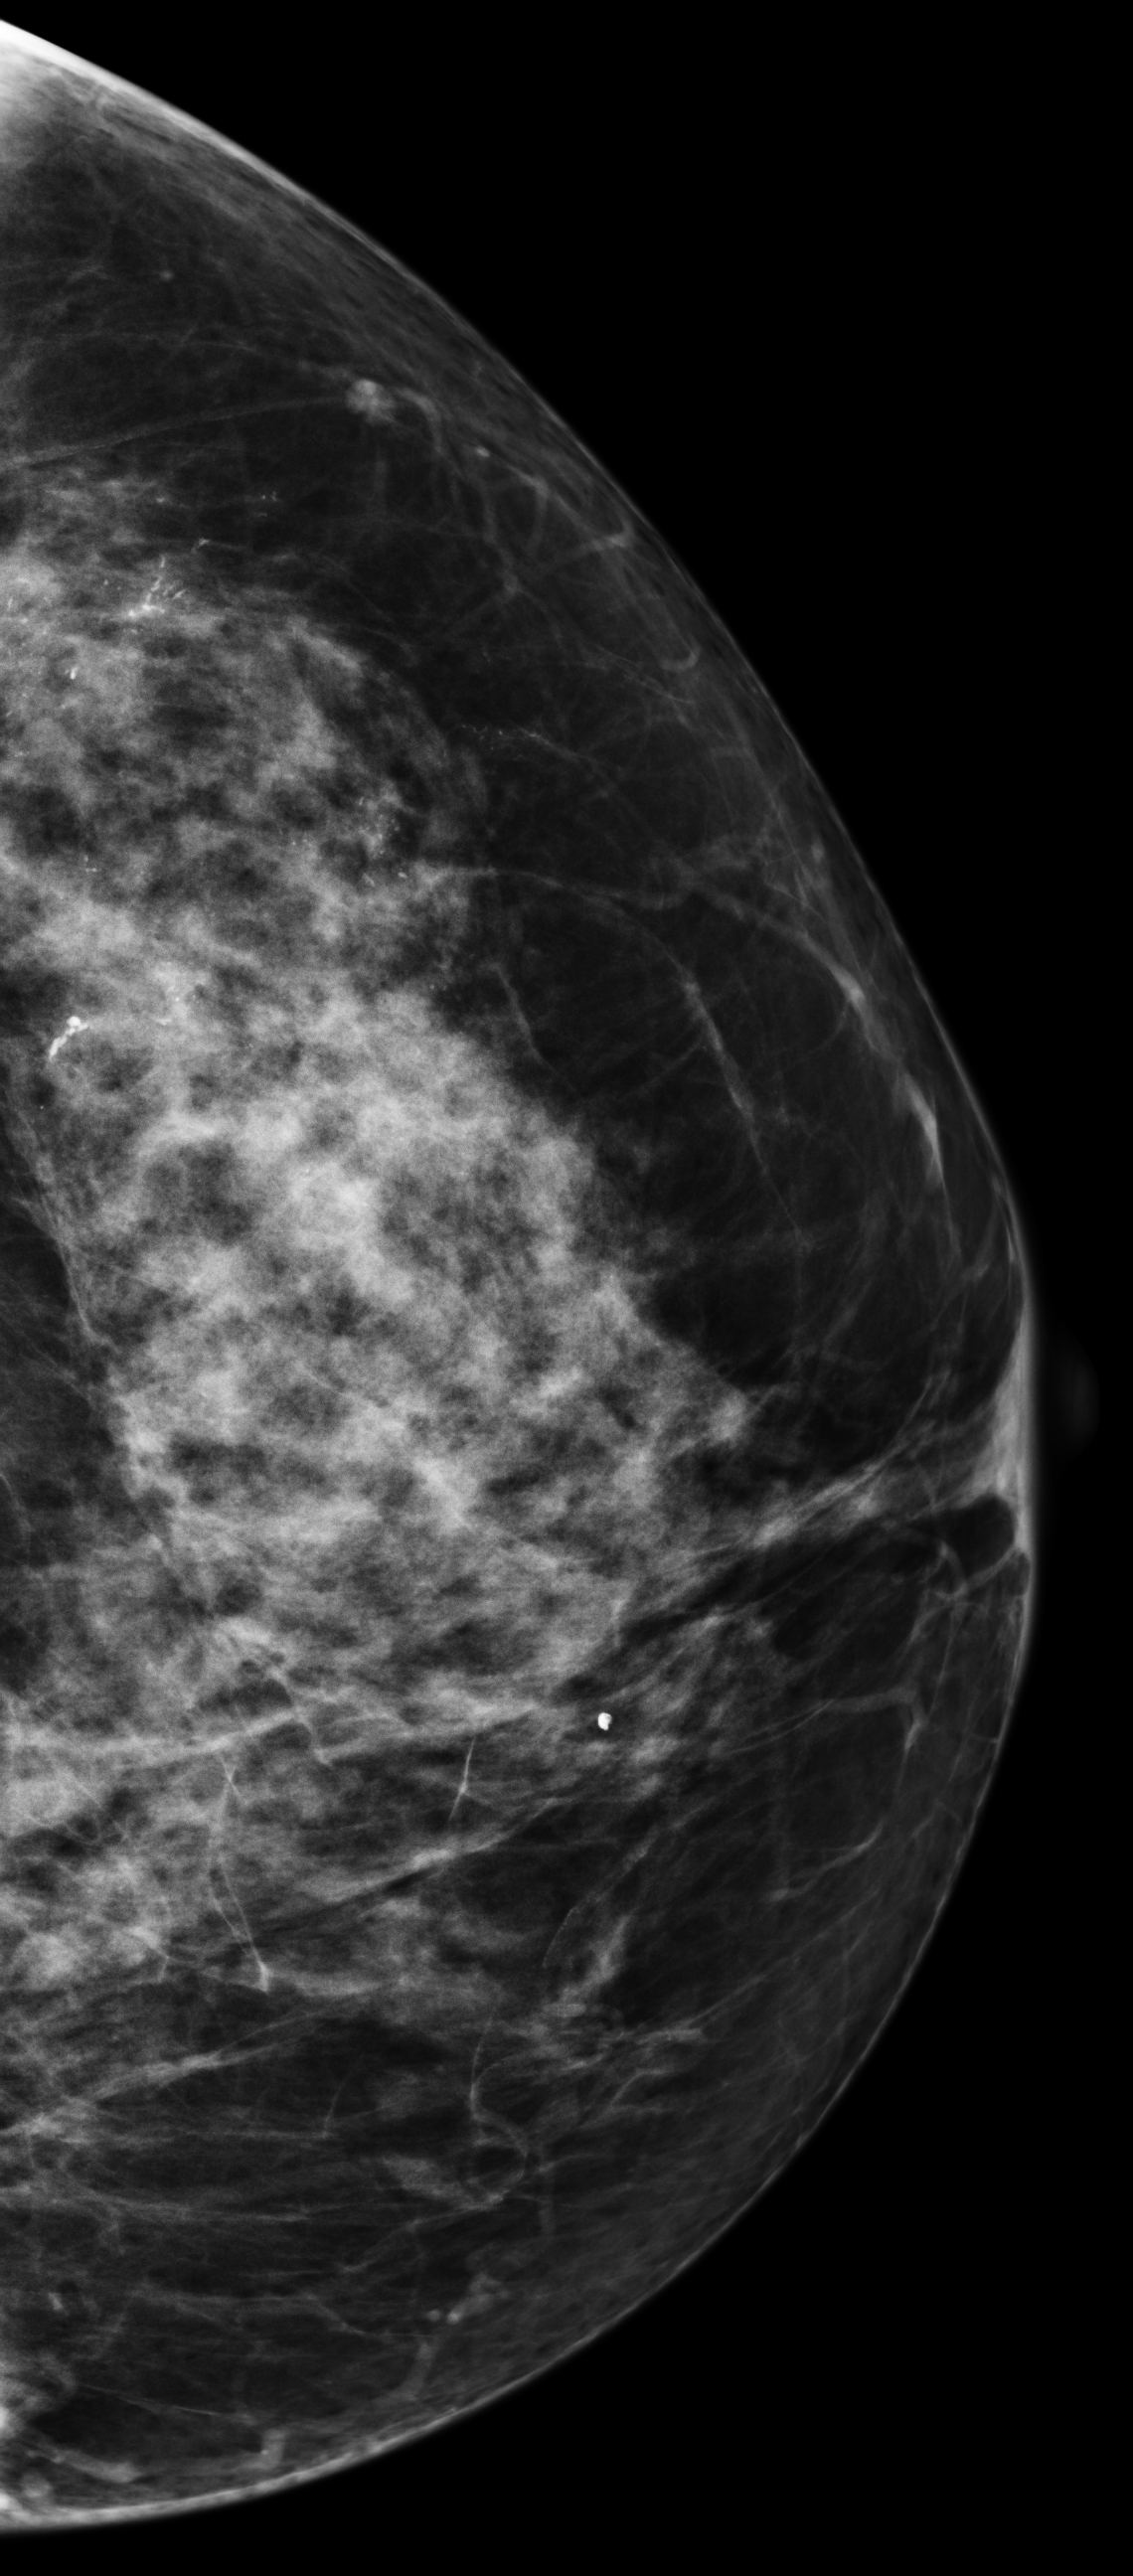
This is the craniocaudal (CC) view of the left breast.
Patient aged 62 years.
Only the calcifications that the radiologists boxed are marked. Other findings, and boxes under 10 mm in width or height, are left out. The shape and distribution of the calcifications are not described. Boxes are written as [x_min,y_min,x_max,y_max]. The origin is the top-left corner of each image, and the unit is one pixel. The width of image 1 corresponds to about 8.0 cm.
Microcalcifications are marked in image 1 (one box): [0,442,615,1095].
Size of the box: about 43 x 46 mm (width x height).
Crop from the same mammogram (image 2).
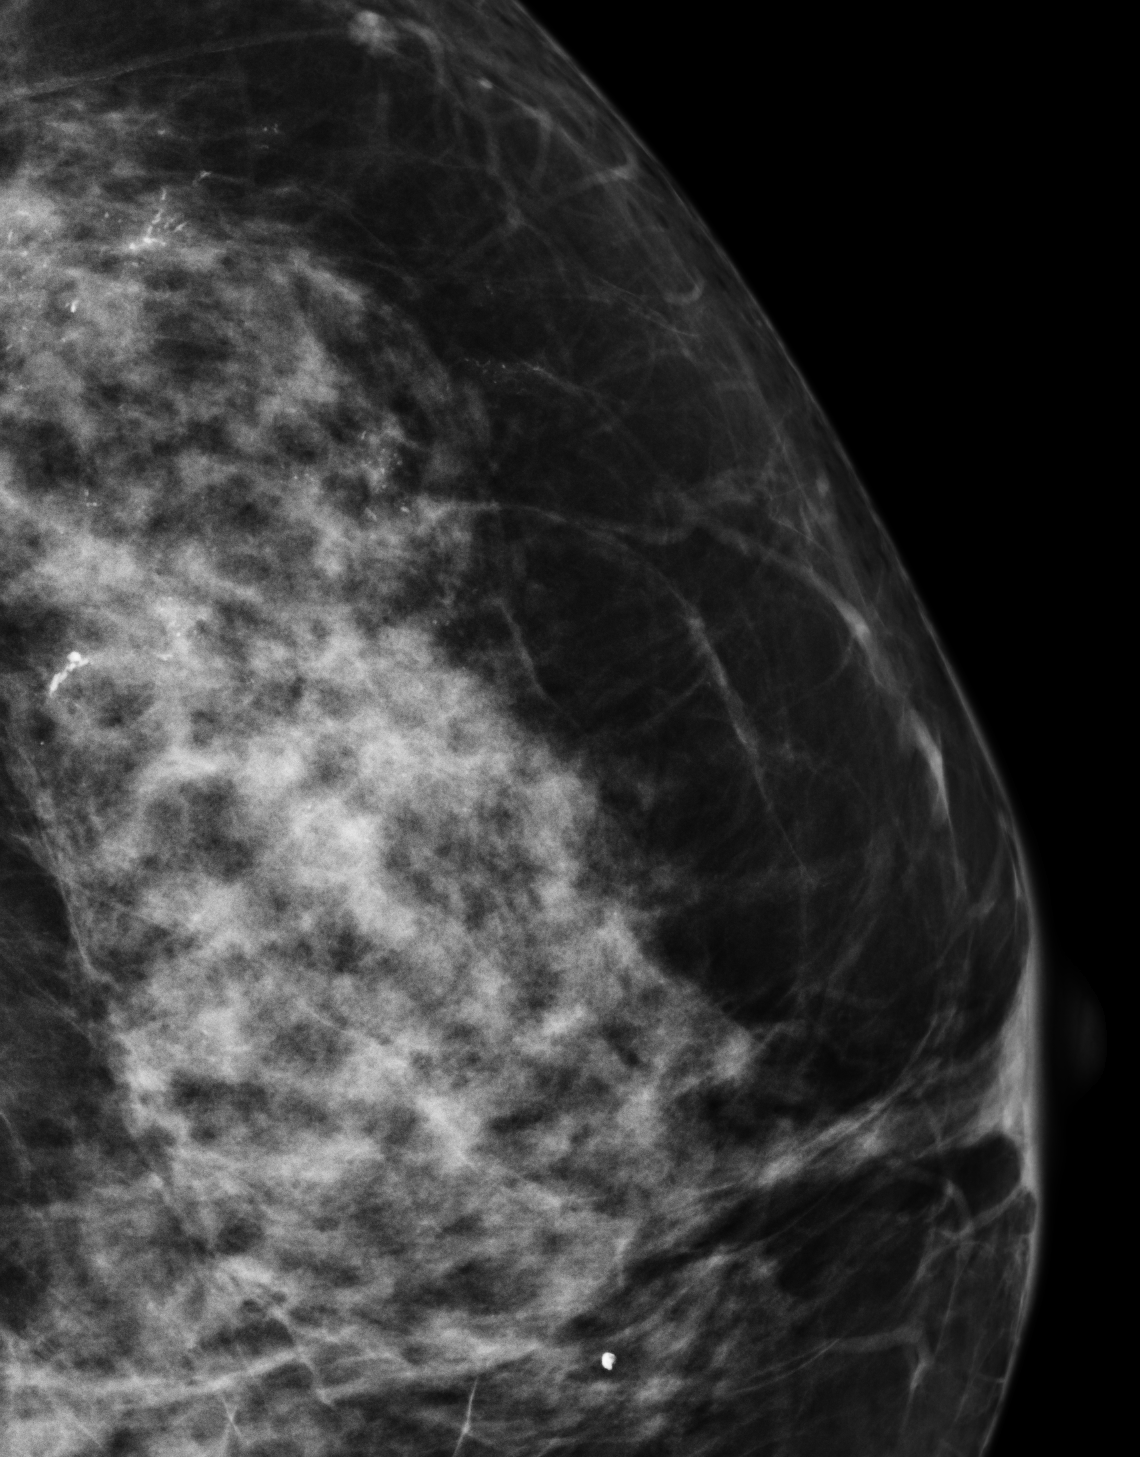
In image 2, the box around the marked calcifications lies at [0,74,619,731].